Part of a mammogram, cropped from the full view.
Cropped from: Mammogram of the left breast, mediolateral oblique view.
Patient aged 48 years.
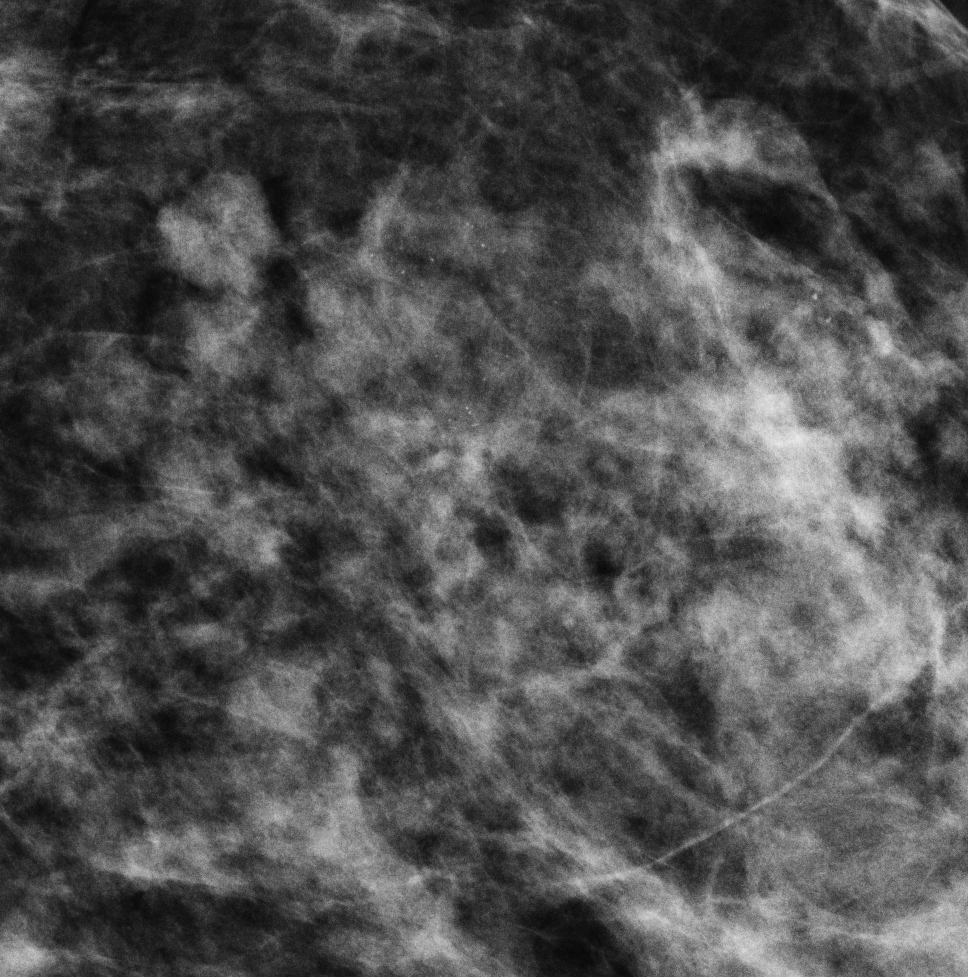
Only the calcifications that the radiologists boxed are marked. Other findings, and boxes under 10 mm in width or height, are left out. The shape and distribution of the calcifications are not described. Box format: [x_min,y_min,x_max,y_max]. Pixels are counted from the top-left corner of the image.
Microcalcifications are marked (one box): [337,198,593,376].